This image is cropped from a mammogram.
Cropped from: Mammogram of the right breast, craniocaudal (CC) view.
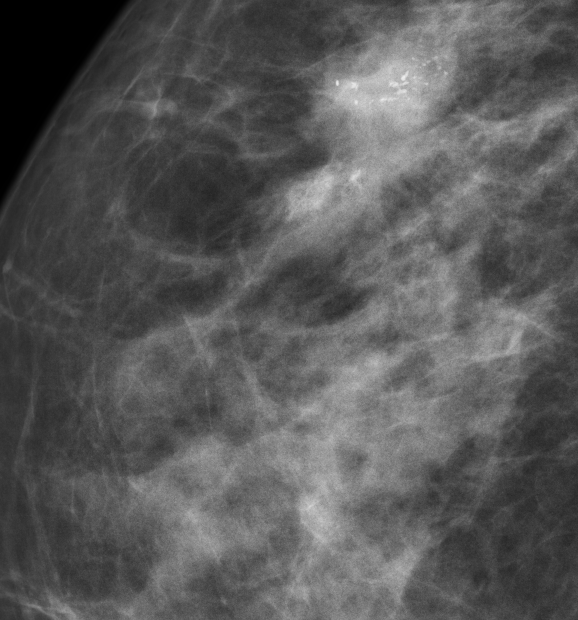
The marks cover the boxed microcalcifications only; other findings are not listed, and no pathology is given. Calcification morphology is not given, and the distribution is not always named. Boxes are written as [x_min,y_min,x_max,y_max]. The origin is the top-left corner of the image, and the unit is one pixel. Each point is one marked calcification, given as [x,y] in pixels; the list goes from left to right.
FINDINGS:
Marked: microcalcifications, at [319,27,468,118].
15 individual microcalcifications are marked: [337,83], [354,85], [356,102], [382,99], [394,84], [403,77], [404,91], [413,58], [415,77], [424,64], [426,83], [428,61], [436,57], [439,67], [445,73].